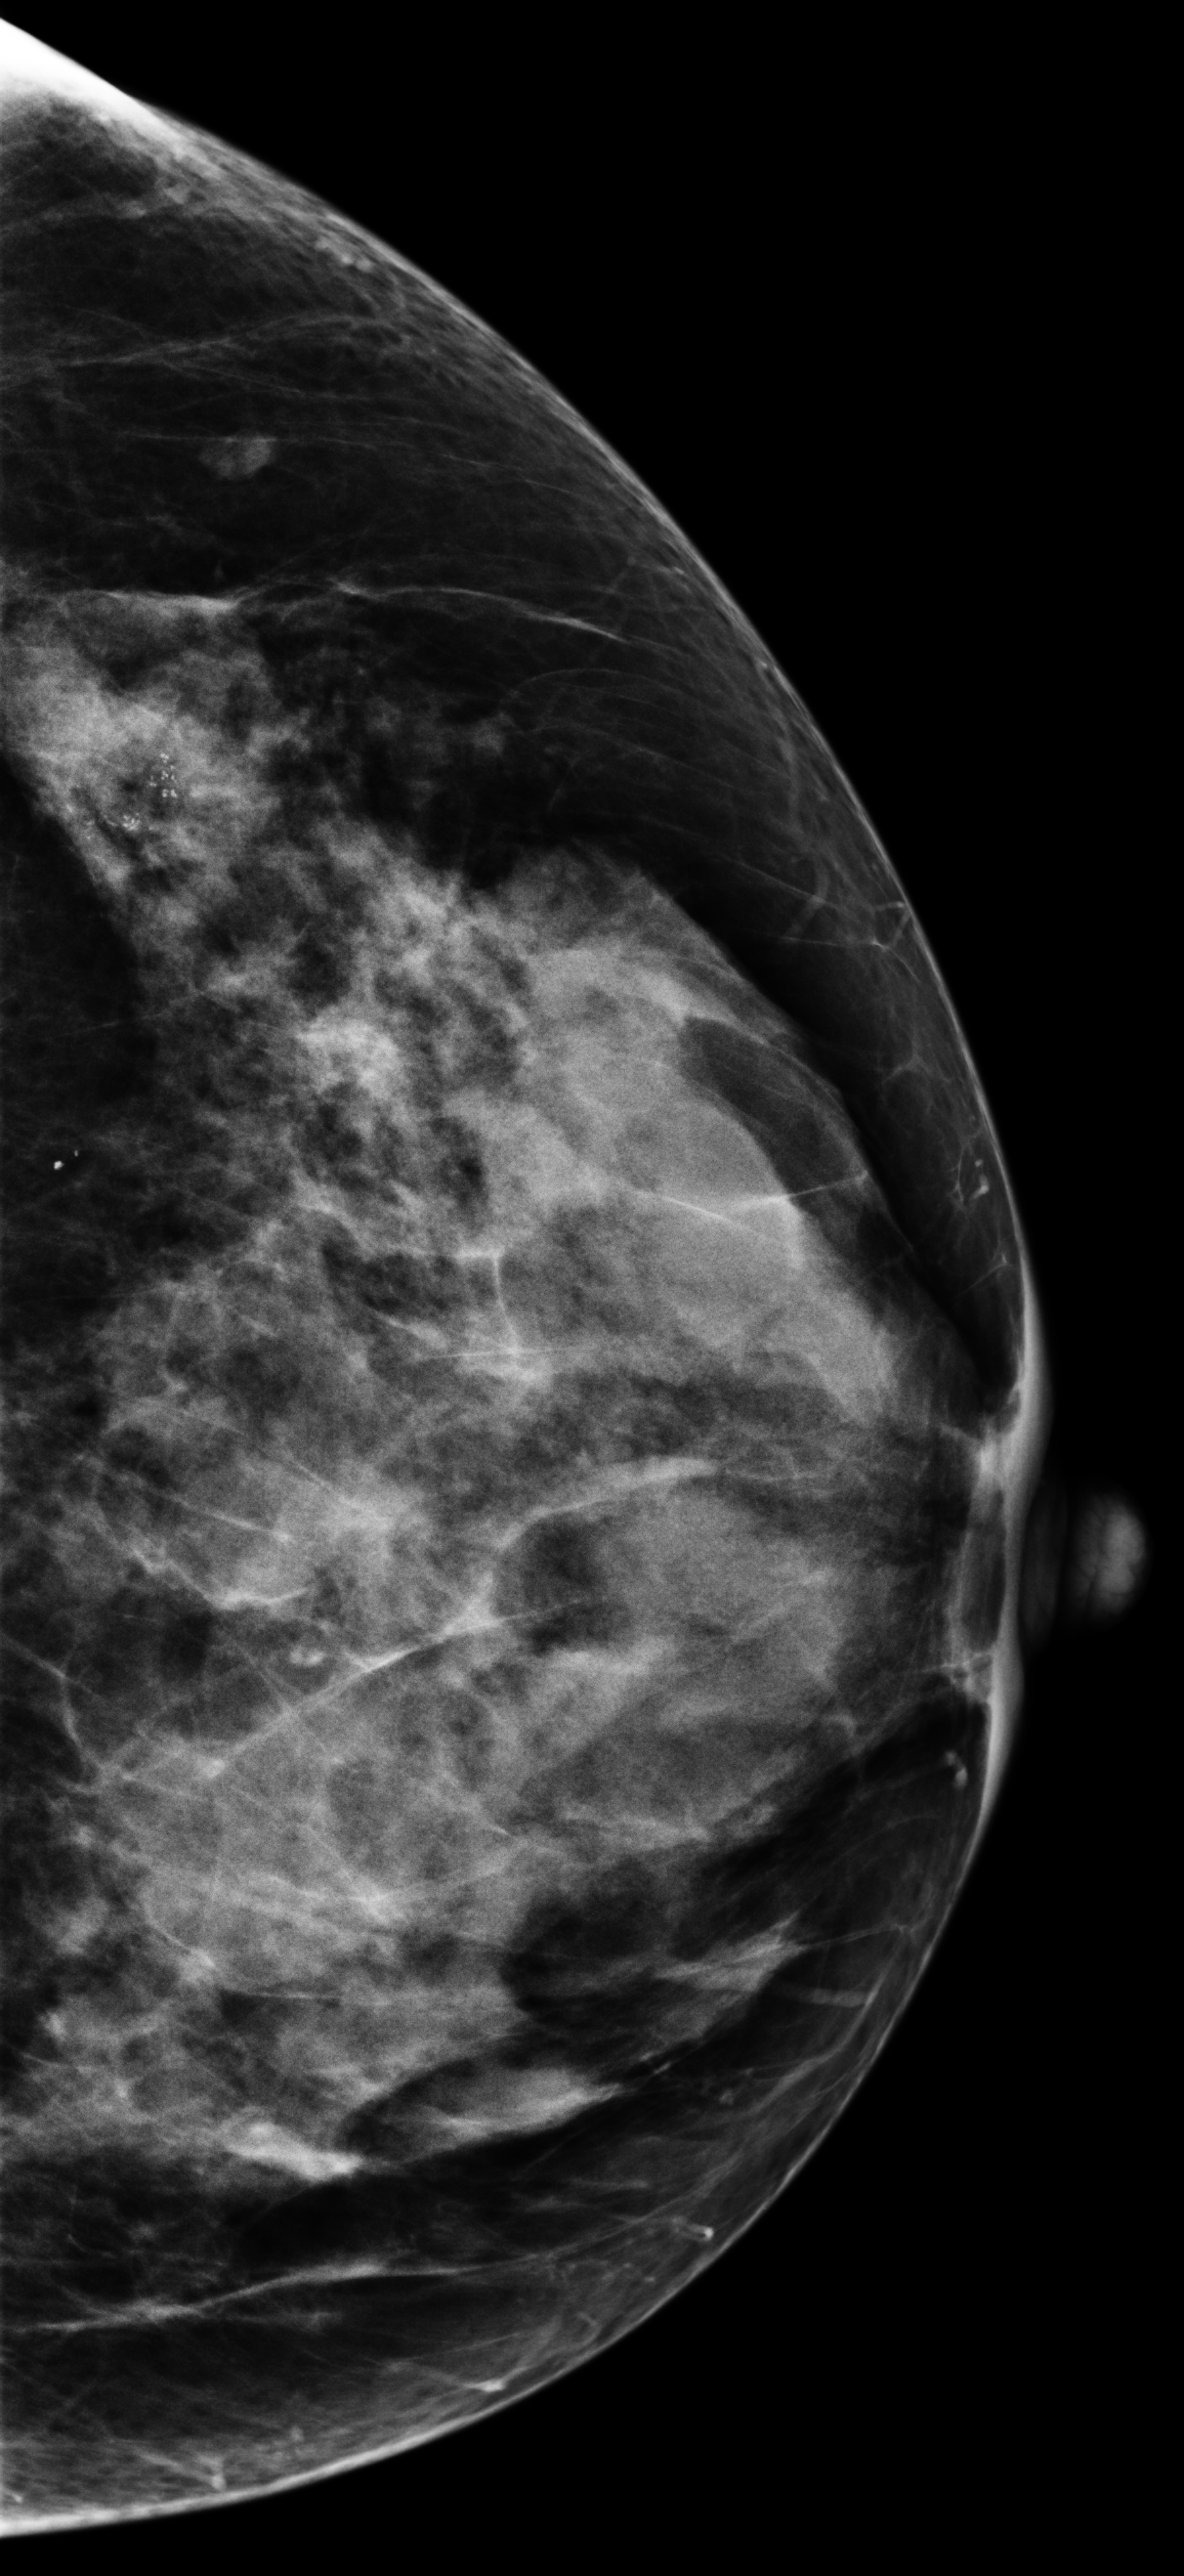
Left CC mammogram.
Mammography unit: Hologic.
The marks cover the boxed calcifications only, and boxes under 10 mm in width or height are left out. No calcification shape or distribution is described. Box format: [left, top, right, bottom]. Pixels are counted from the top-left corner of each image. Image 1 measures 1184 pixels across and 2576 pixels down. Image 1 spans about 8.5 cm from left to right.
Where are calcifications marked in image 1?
The radiologists marked calcifications in image 1: [1, 531, 260, 873].
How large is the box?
The box measures about 19 x 25 mm (width x height).
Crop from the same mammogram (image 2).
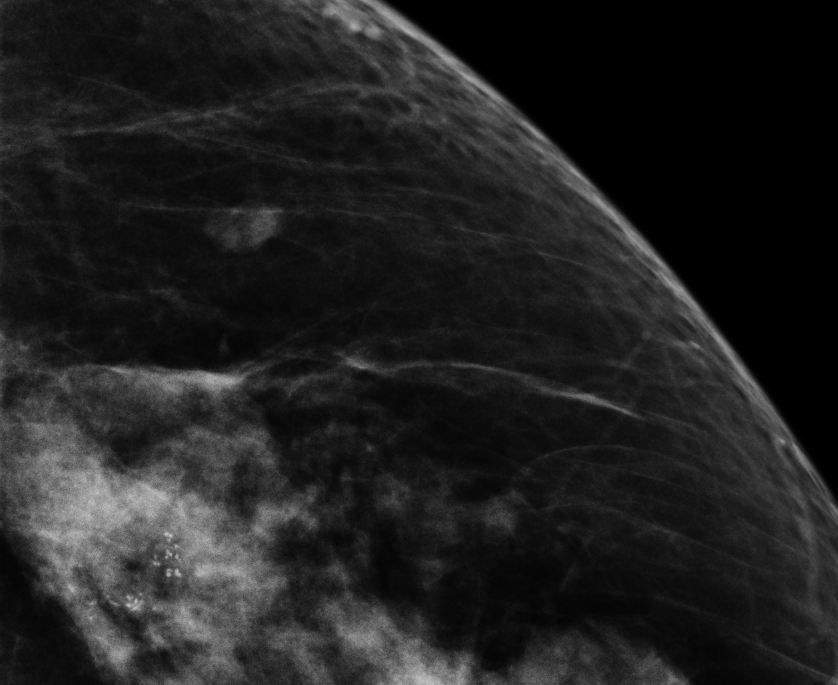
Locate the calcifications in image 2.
Within this crop (image 2) the box around the marked calcifications lies at [1, 304, 266, 654].